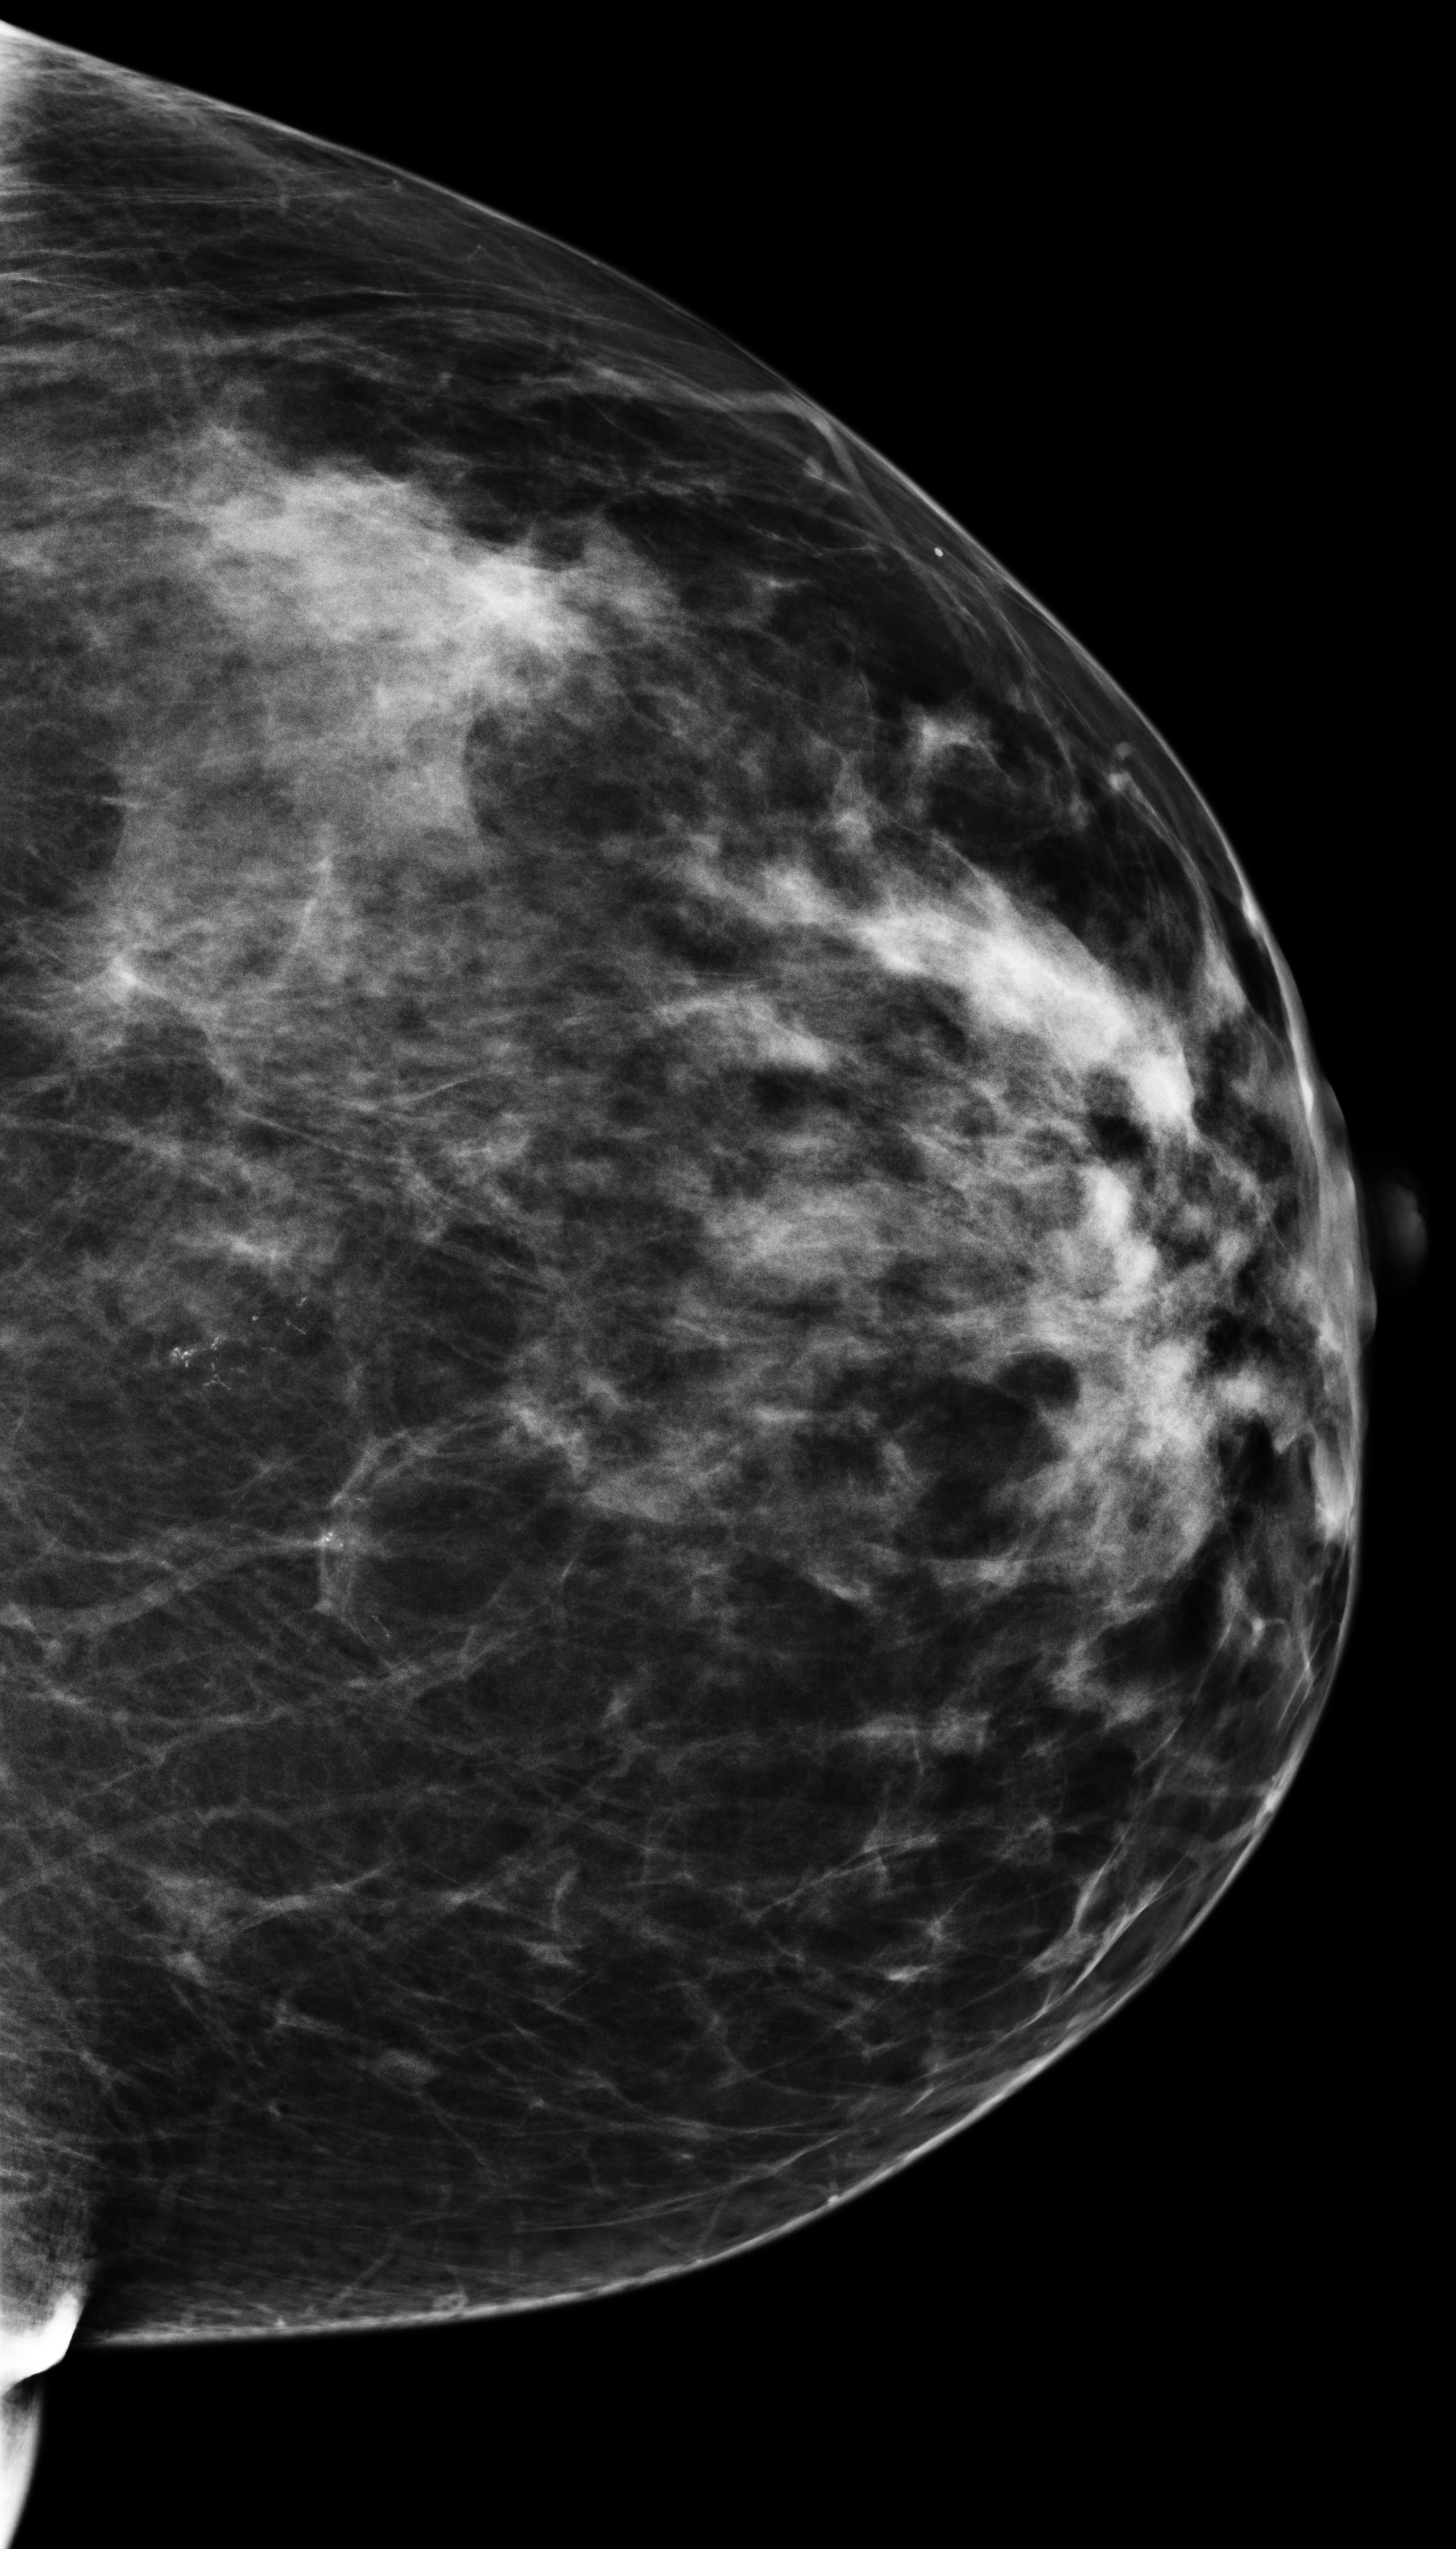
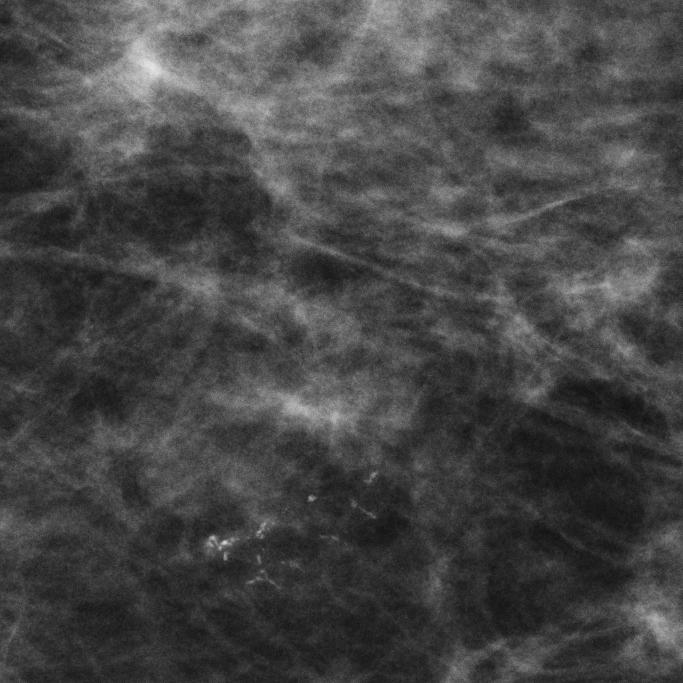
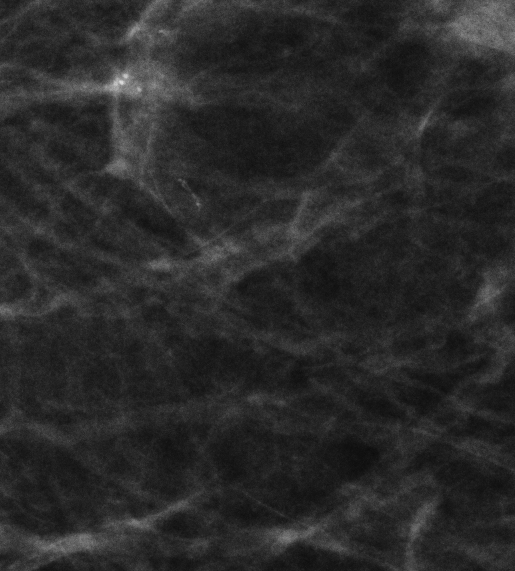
Examination: mammography. Left breast, craniocaudal view.
The image comes from a Hologic system.
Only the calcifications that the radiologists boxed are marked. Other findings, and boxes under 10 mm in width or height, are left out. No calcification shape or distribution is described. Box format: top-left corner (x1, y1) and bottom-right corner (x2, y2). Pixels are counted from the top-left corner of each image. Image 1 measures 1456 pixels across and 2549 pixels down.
Marked calcifications in image 1: {"x1": 132, "y1": 1267, "x2": 335, "y2": 1417}; {"x1": 283, "y1": 1498, "x2": 434, "y2": 1664}
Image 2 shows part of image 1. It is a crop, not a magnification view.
Marked calcifications in image 2: {"x1": 156, "y1": 433, "x2": 413, "y2": 624}
Image 2 contains the first of the boxes listed for image 1.
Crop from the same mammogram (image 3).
Marked calcifications in image 3: {"x1": 66, "y1": 30, "x2": 257, "y2": 240}
Image 3 contains the second of the boxes listed for image 1.